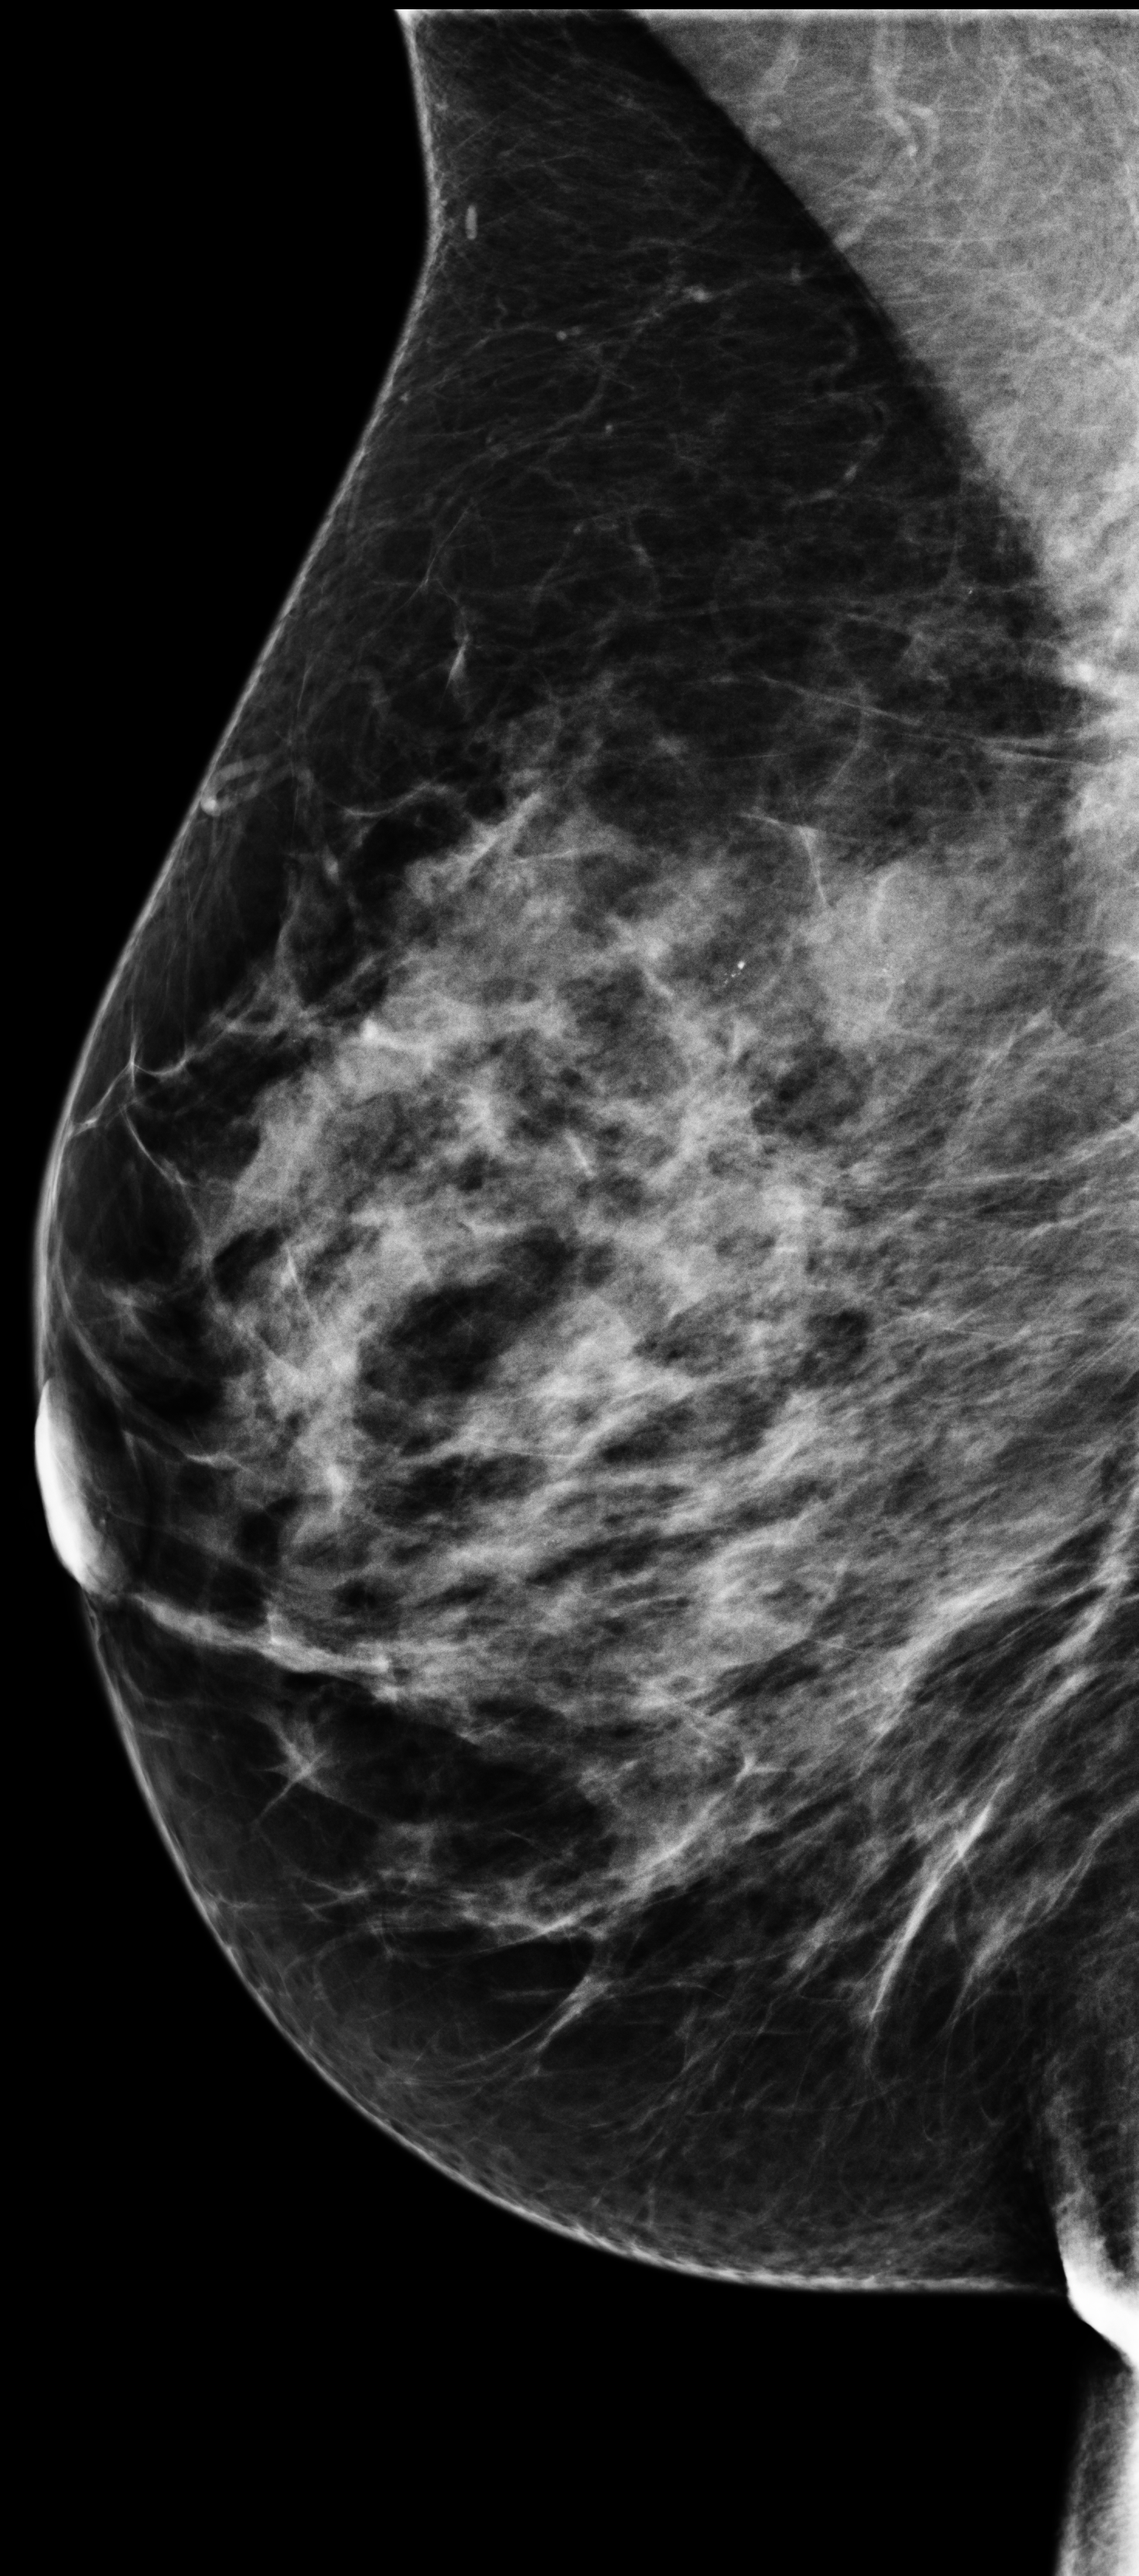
Right mediolateral oblique (MLO) mammogram.
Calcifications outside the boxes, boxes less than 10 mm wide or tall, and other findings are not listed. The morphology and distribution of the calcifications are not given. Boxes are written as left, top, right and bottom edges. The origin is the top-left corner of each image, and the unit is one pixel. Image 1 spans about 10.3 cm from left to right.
{"image": 1, "finding": "microcalcifications", "boxes": [{"left": 709, "top": 889, "right": 922, "bottom": 1019}], "box_sizes": ["19 x 12 mm"]}
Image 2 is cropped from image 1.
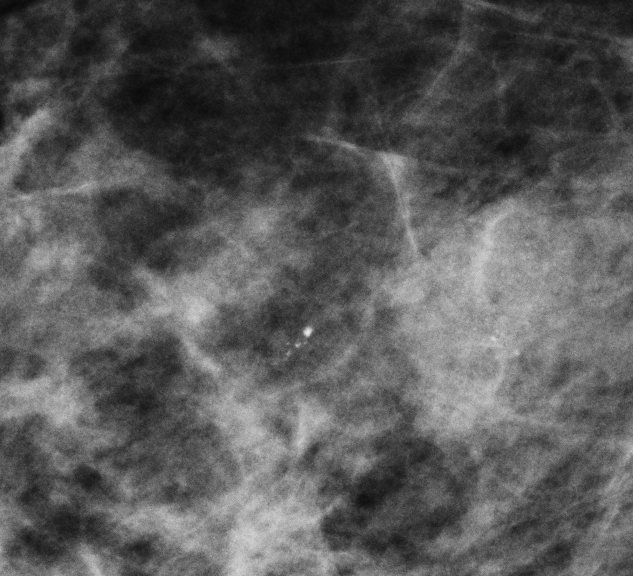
{"image": 2, "finding": "microcalcifications", "boxes": [{"left": 266, "top": 234, "right": 541, "bottom": 402}]}